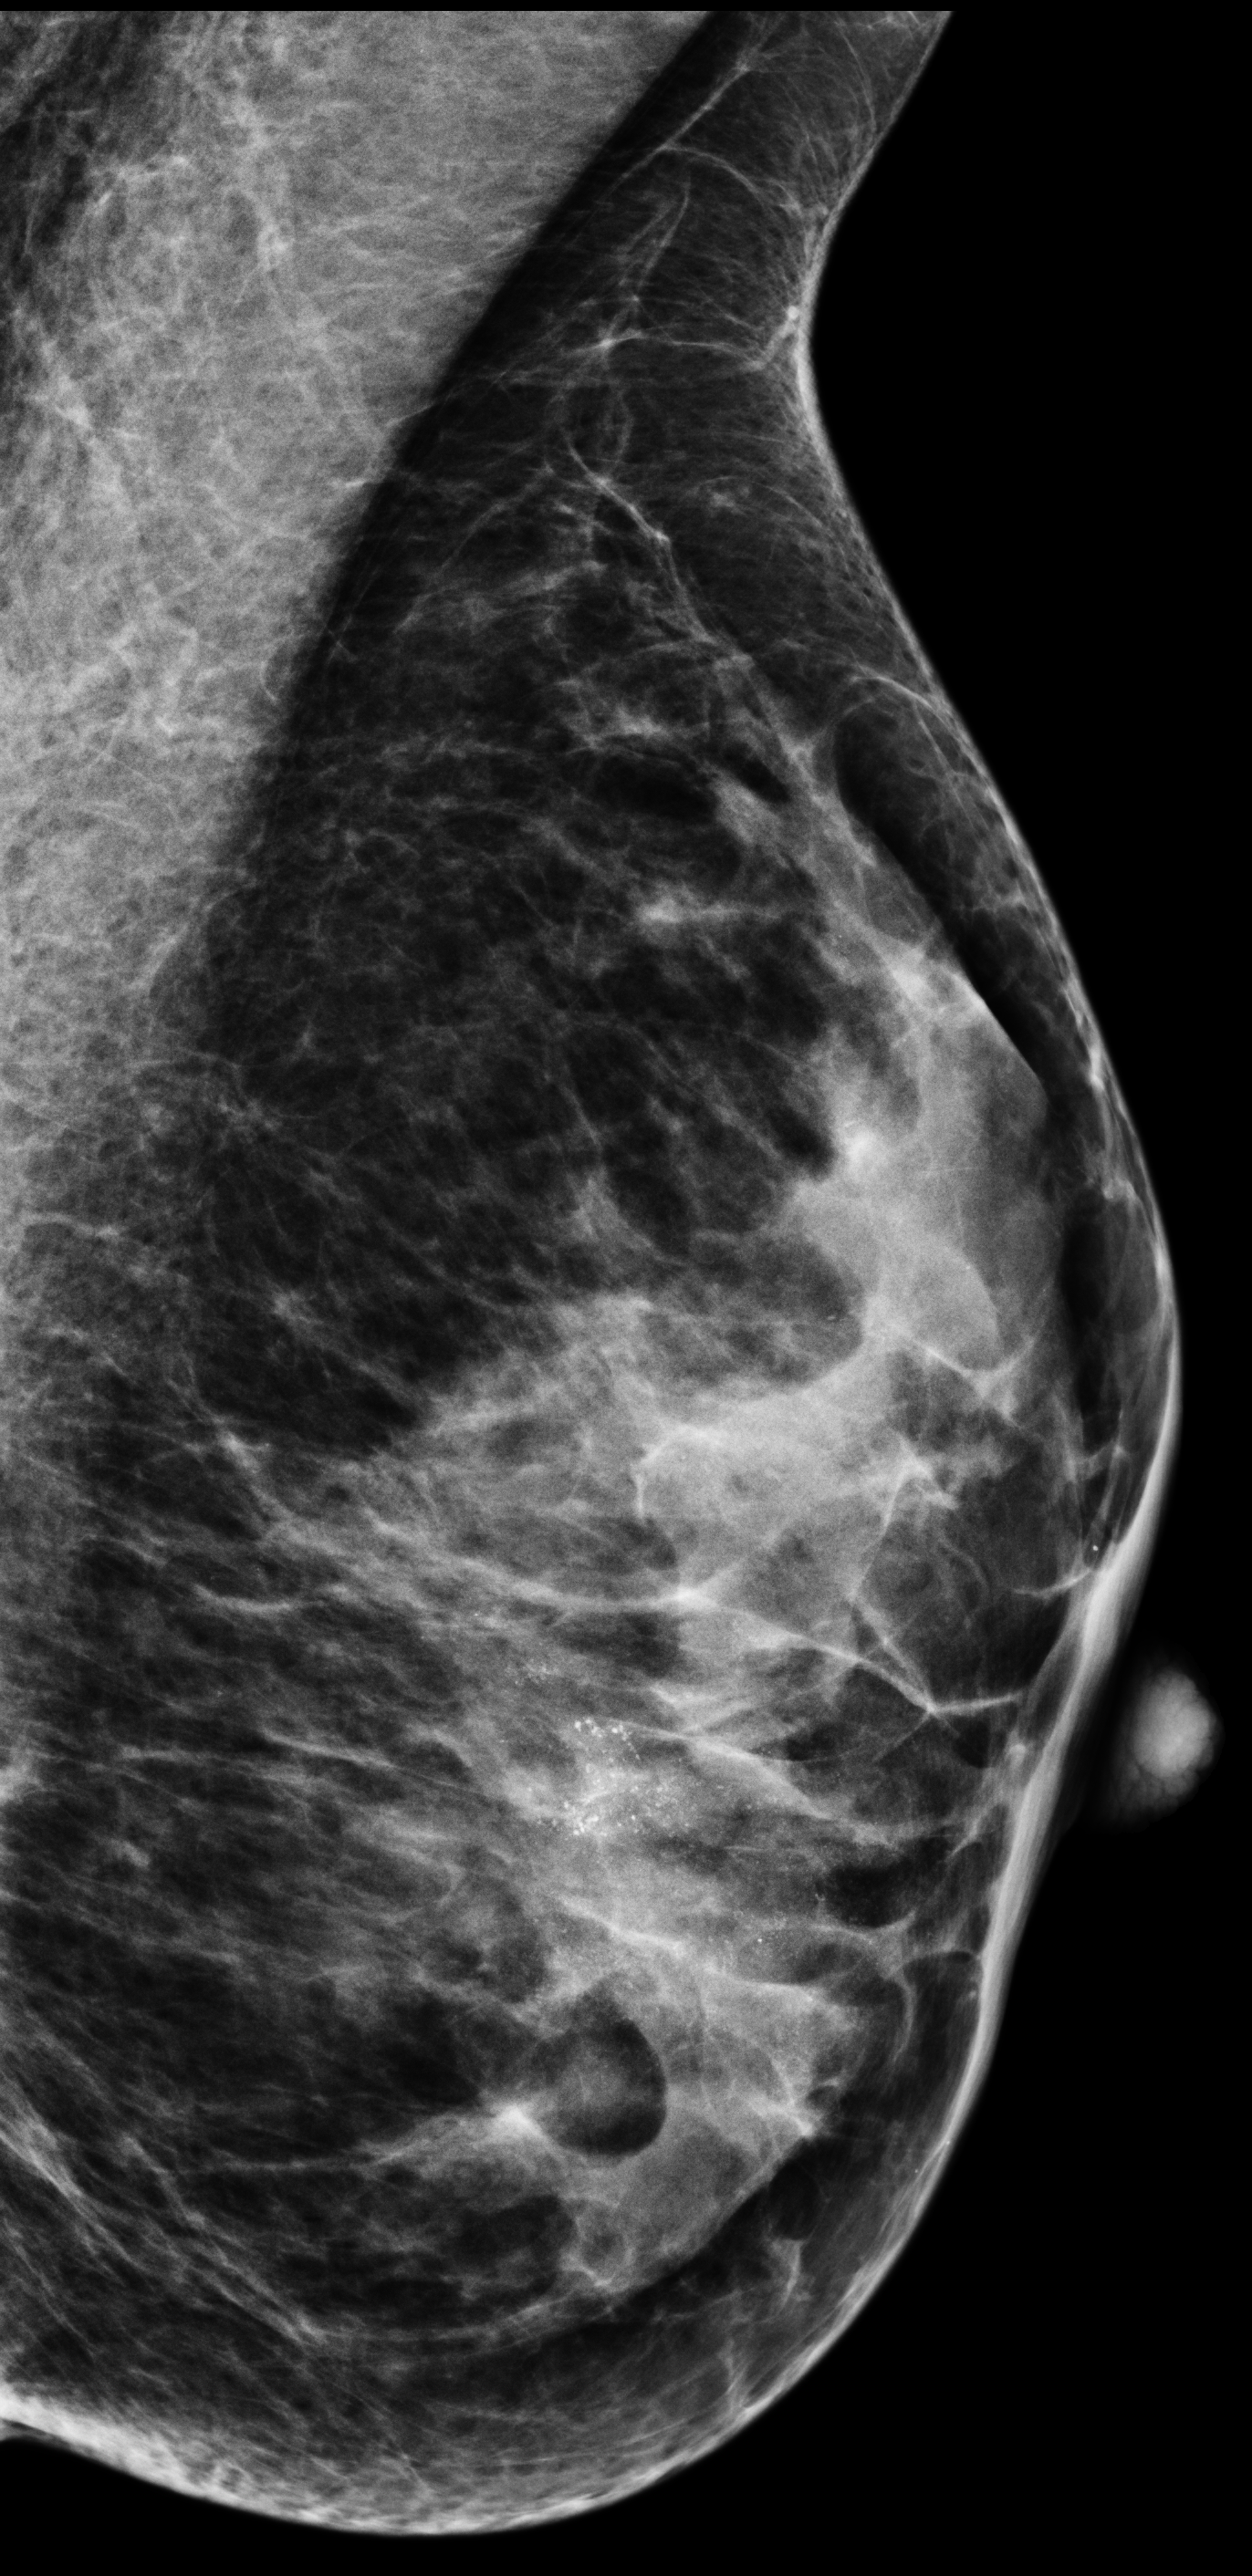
This is the mediolateral oblique (MLO) view of the left breast.
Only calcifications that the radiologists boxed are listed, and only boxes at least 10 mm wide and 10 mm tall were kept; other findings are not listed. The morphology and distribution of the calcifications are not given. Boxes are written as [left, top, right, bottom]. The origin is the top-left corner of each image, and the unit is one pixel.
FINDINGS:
Calcifications are marked in image 1 (one box): [399, 1612, 894, 2111].
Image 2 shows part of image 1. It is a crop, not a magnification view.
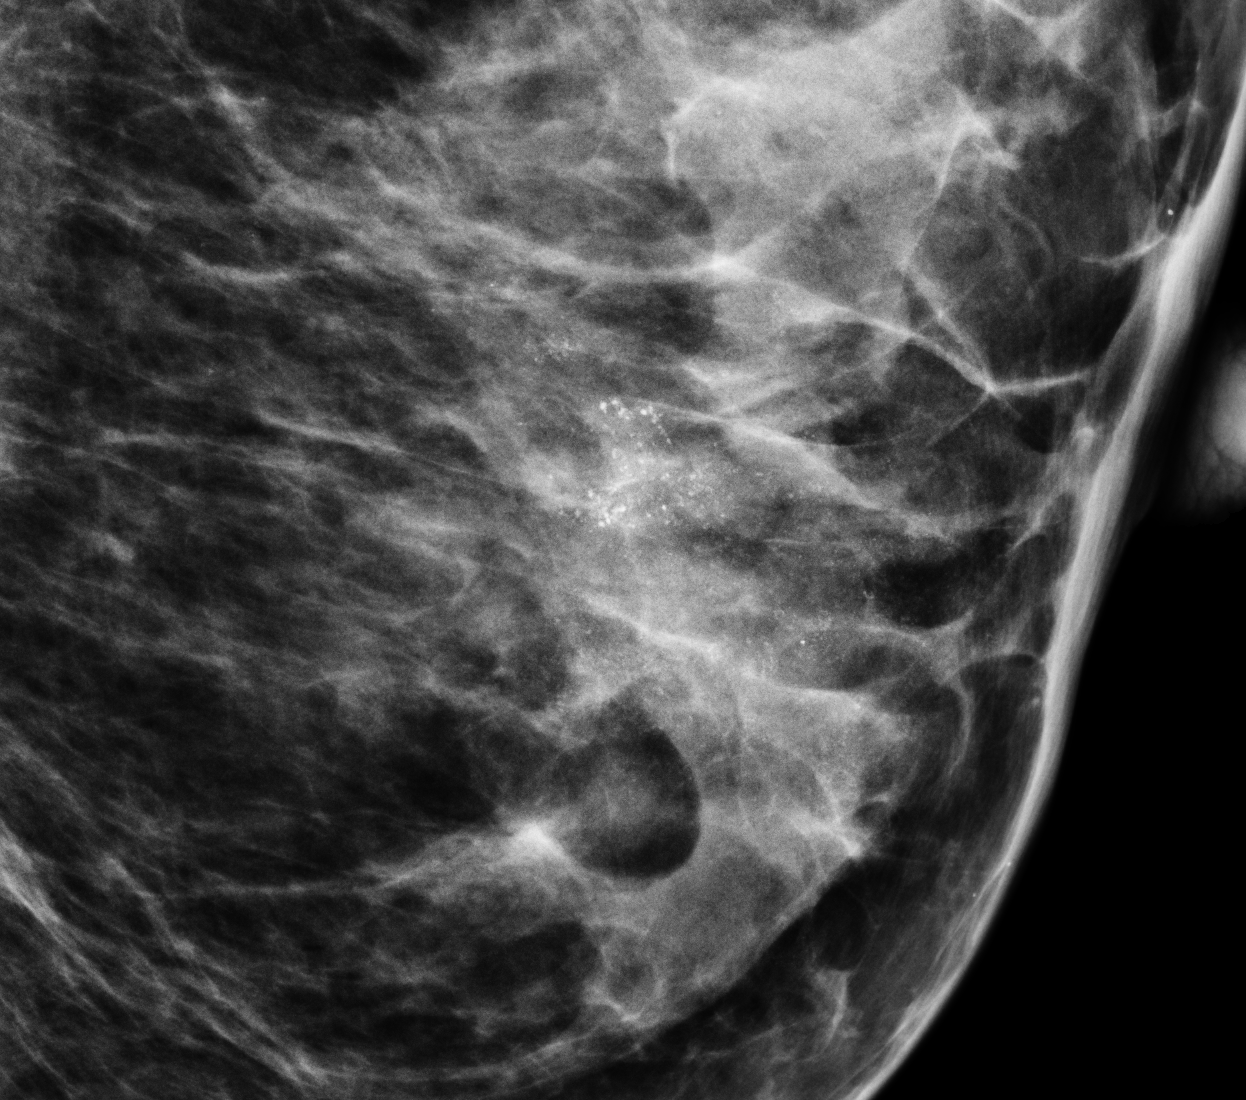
In image 2, the box around the marked calcifications lies at [407, 282, 950, 829].